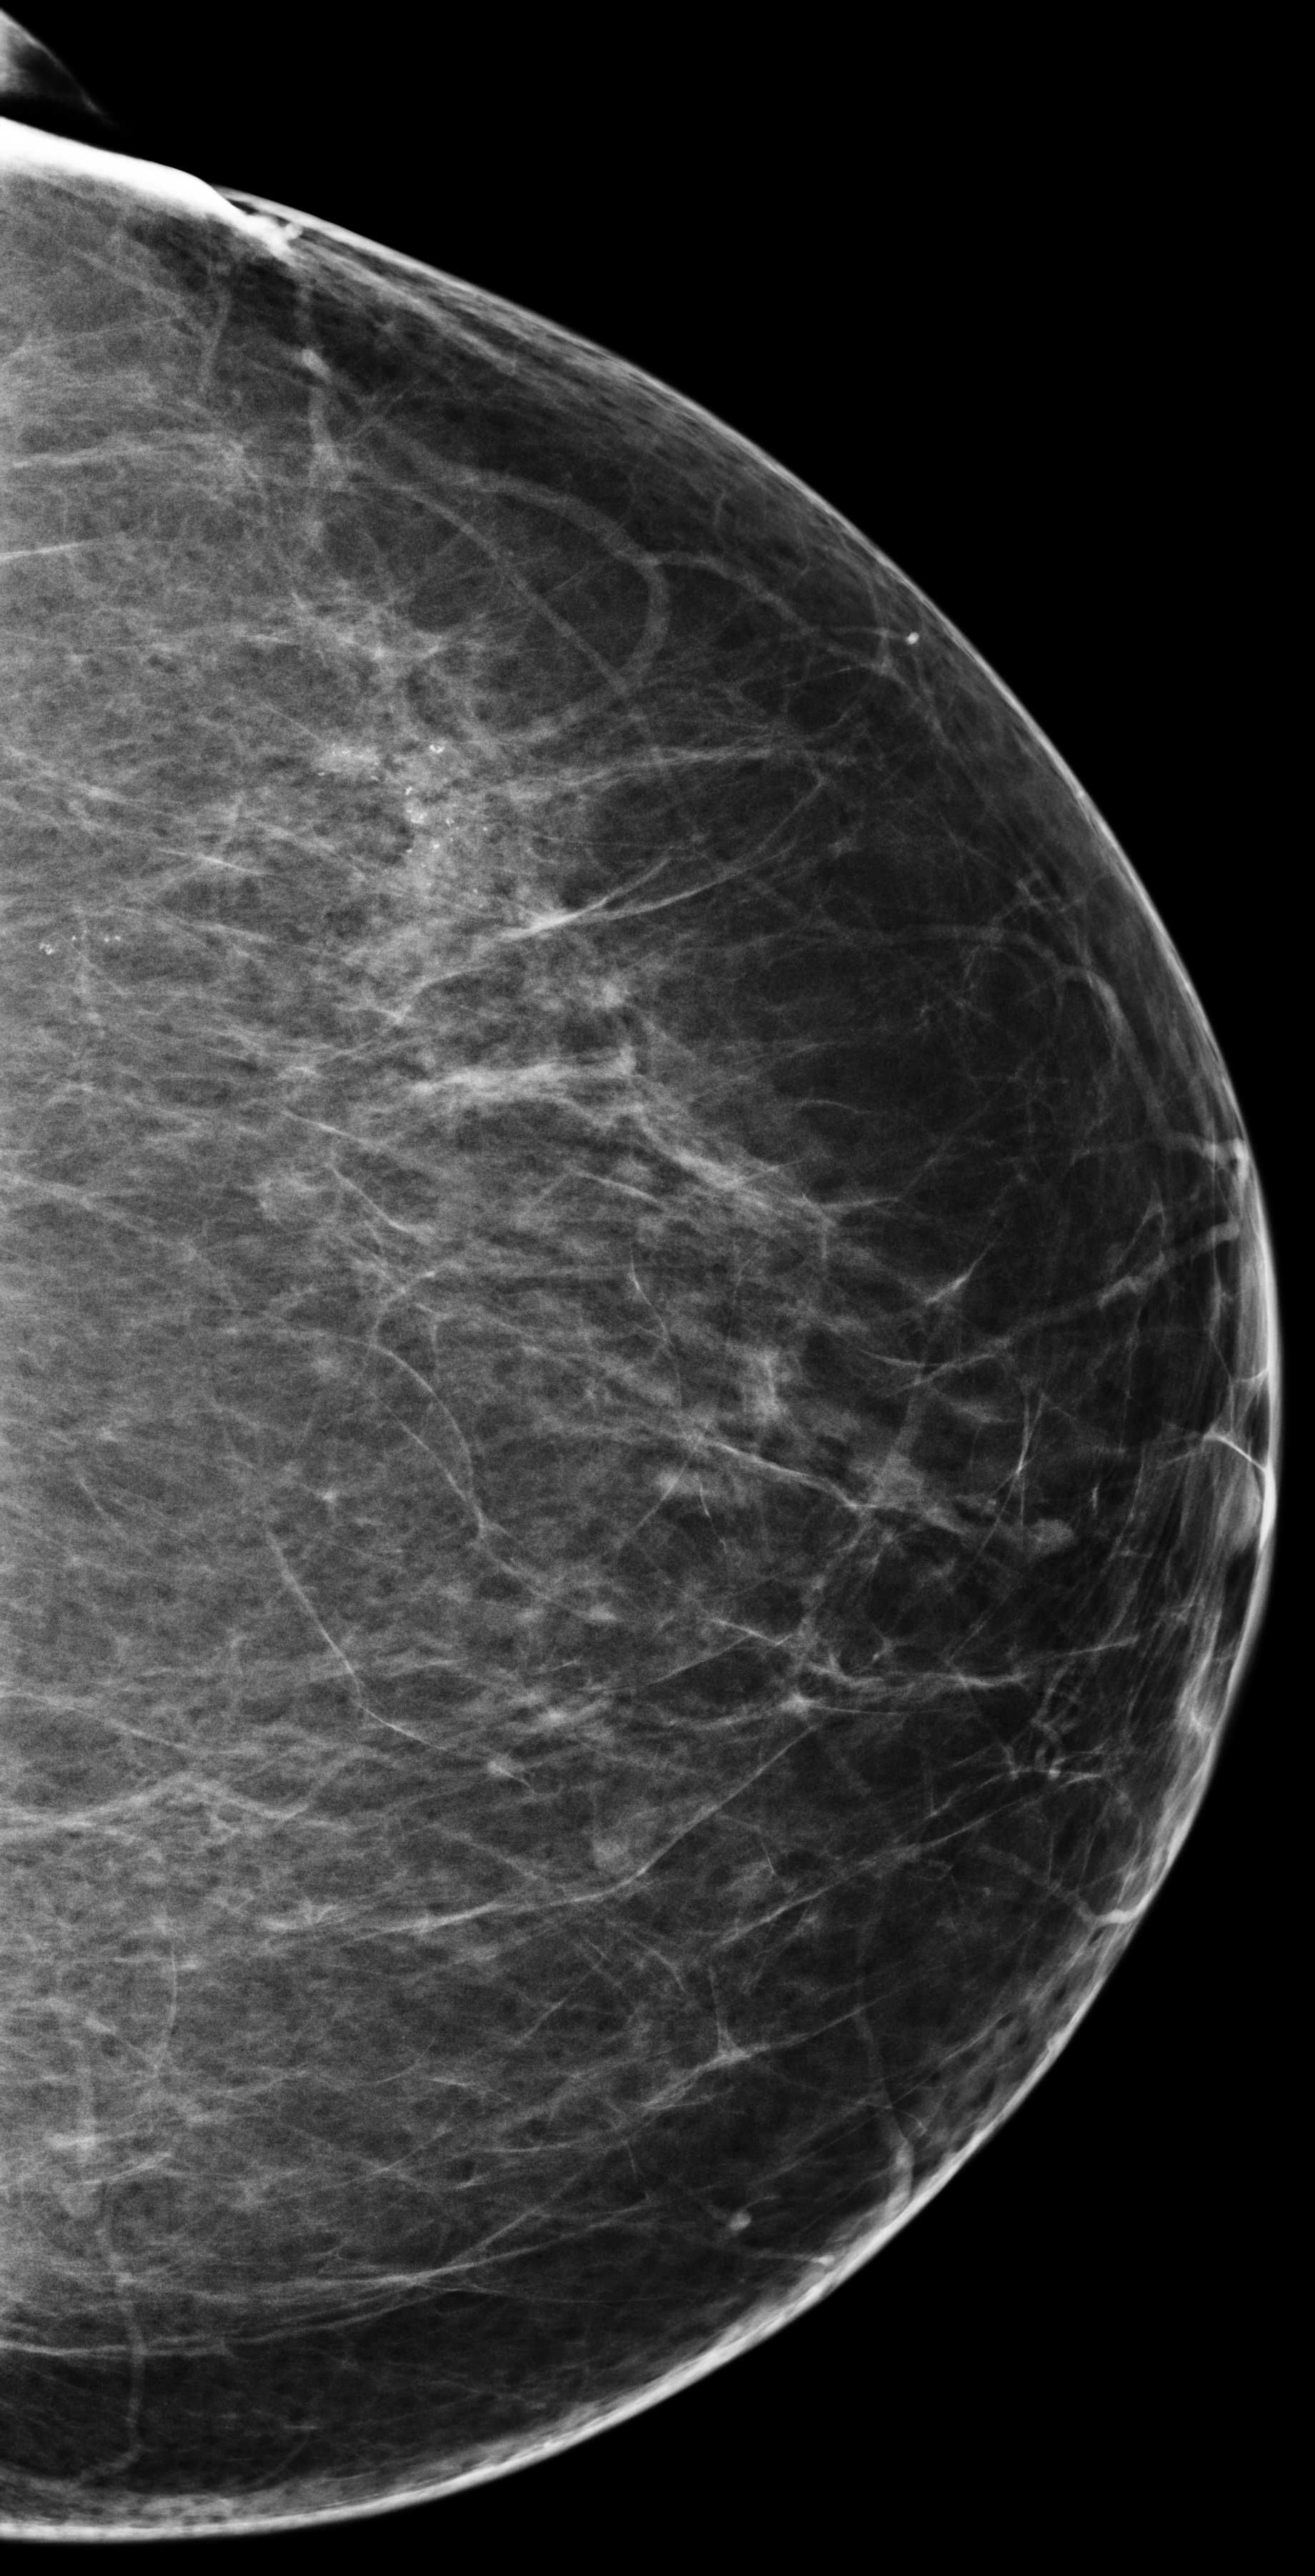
Examination: mammography. Left breast, craniocaudal (CC) view.
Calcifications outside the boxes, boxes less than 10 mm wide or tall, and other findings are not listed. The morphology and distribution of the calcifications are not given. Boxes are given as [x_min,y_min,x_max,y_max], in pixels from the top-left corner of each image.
In image 1, two boxes mark microcalcifications, at [23,866,175,1018] and [325,680,578,933].
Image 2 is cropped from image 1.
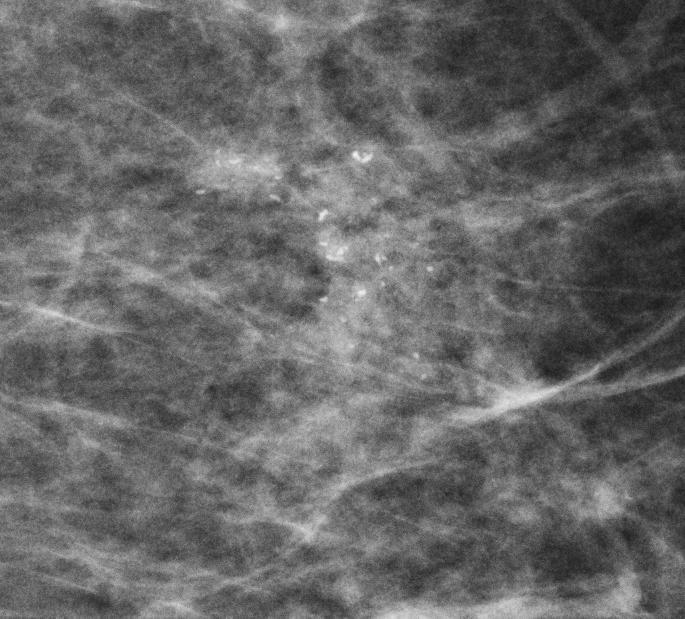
Marked in image 2: microcalcifications, at [206,60,560,414].
Image 2 contains the second of the boxes listed for image 1.